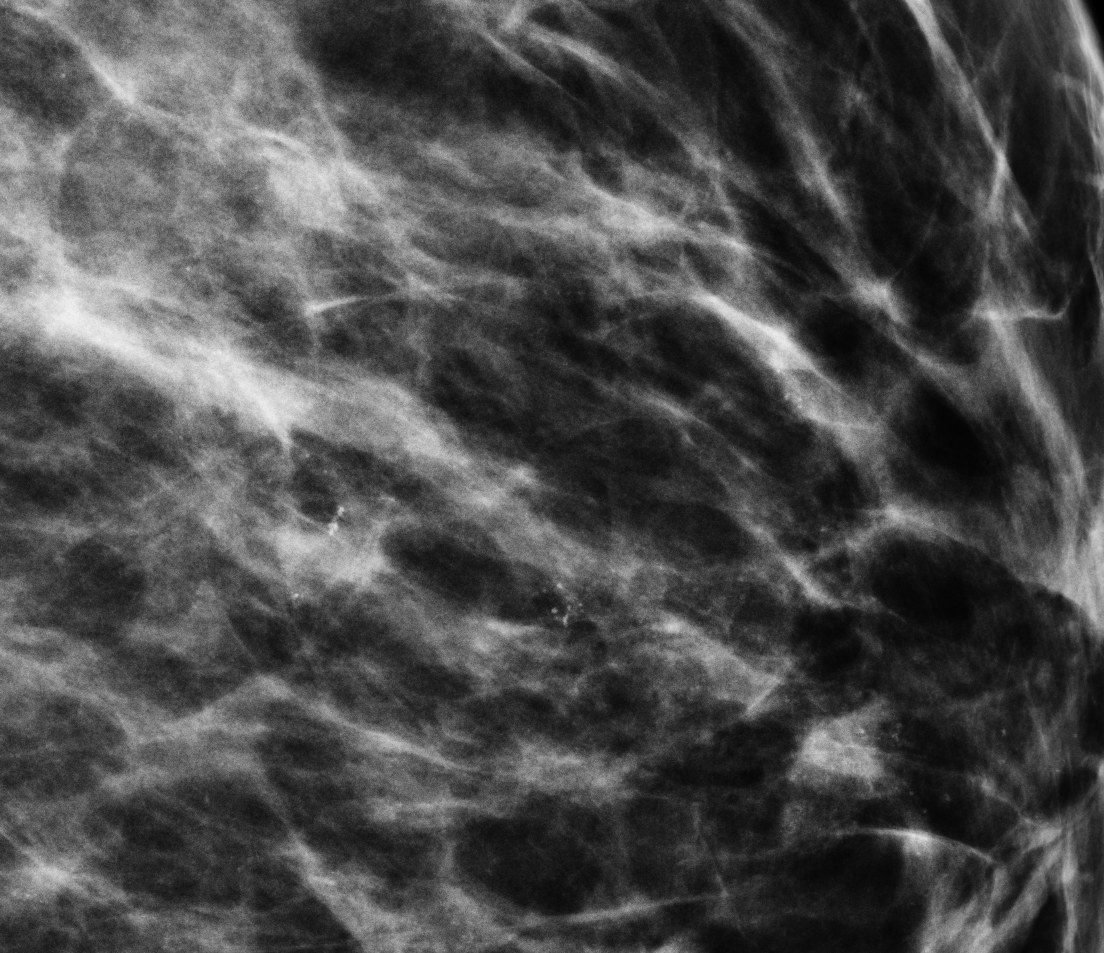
Close-up crop from a mammogram.
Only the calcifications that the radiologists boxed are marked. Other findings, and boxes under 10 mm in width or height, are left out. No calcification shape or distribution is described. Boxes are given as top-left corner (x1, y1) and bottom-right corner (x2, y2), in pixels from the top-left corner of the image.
Calcifications are marked (one box): (x1=235, y1=390, x2=678, y2=710).